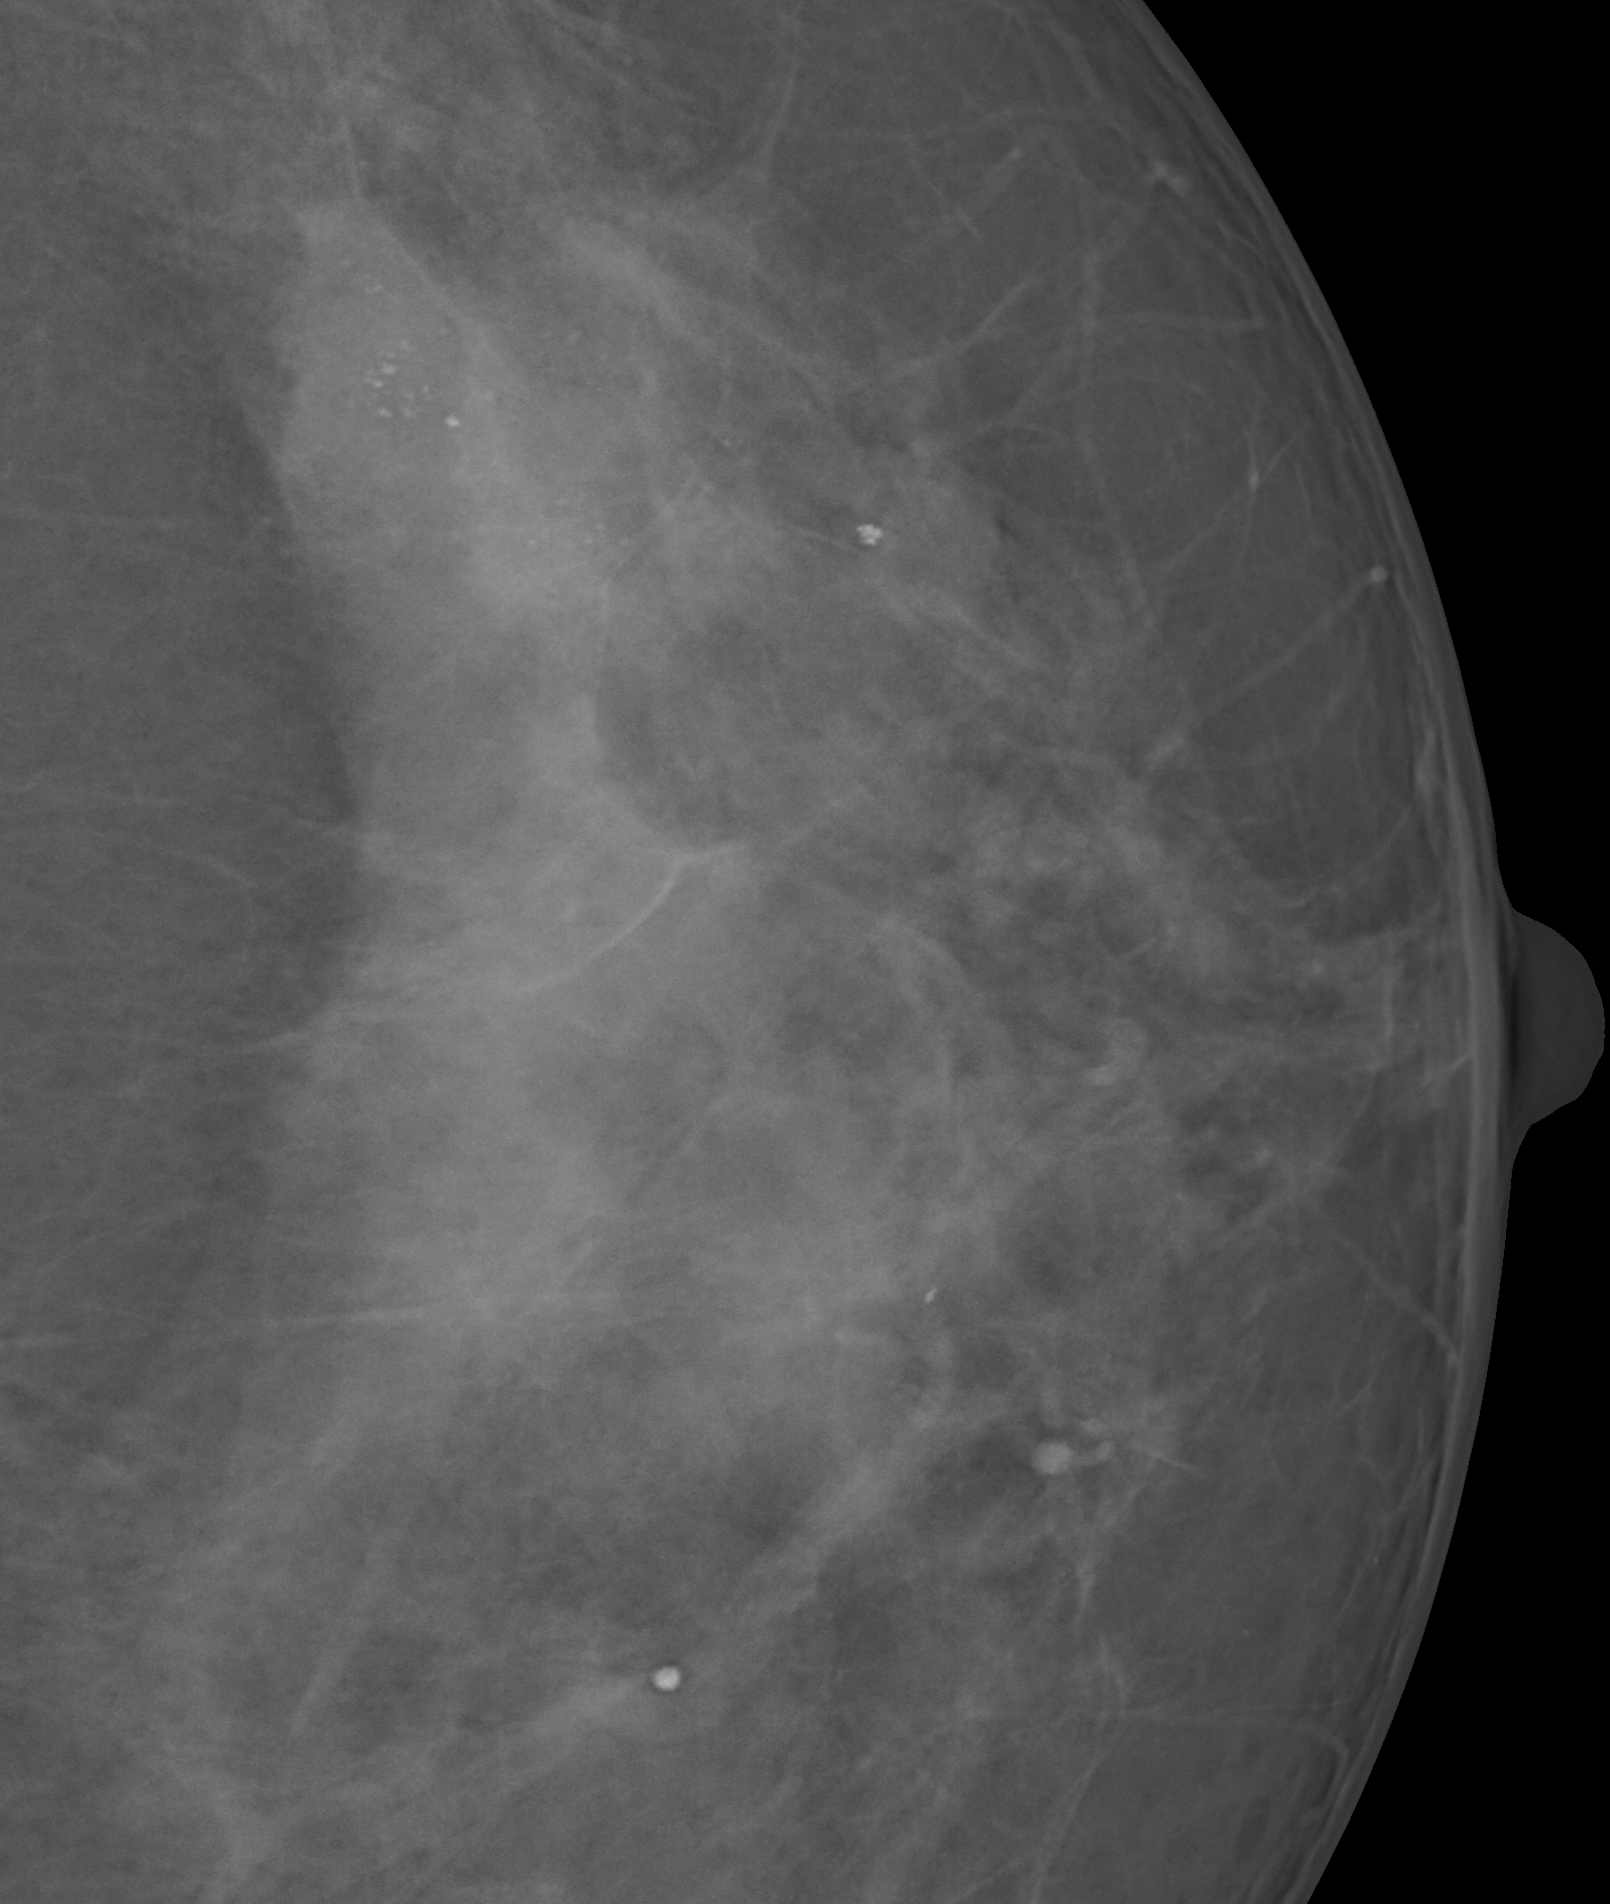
Close-up crop from a mammogram.
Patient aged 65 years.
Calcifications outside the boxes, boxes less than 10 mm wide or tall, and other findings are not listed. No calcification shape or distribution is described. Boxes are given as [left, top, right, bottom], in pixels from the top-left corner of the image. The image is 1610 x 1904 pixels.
{"finding": "microcalcifications", "boxes": [[266, 217, 726, 632]]}